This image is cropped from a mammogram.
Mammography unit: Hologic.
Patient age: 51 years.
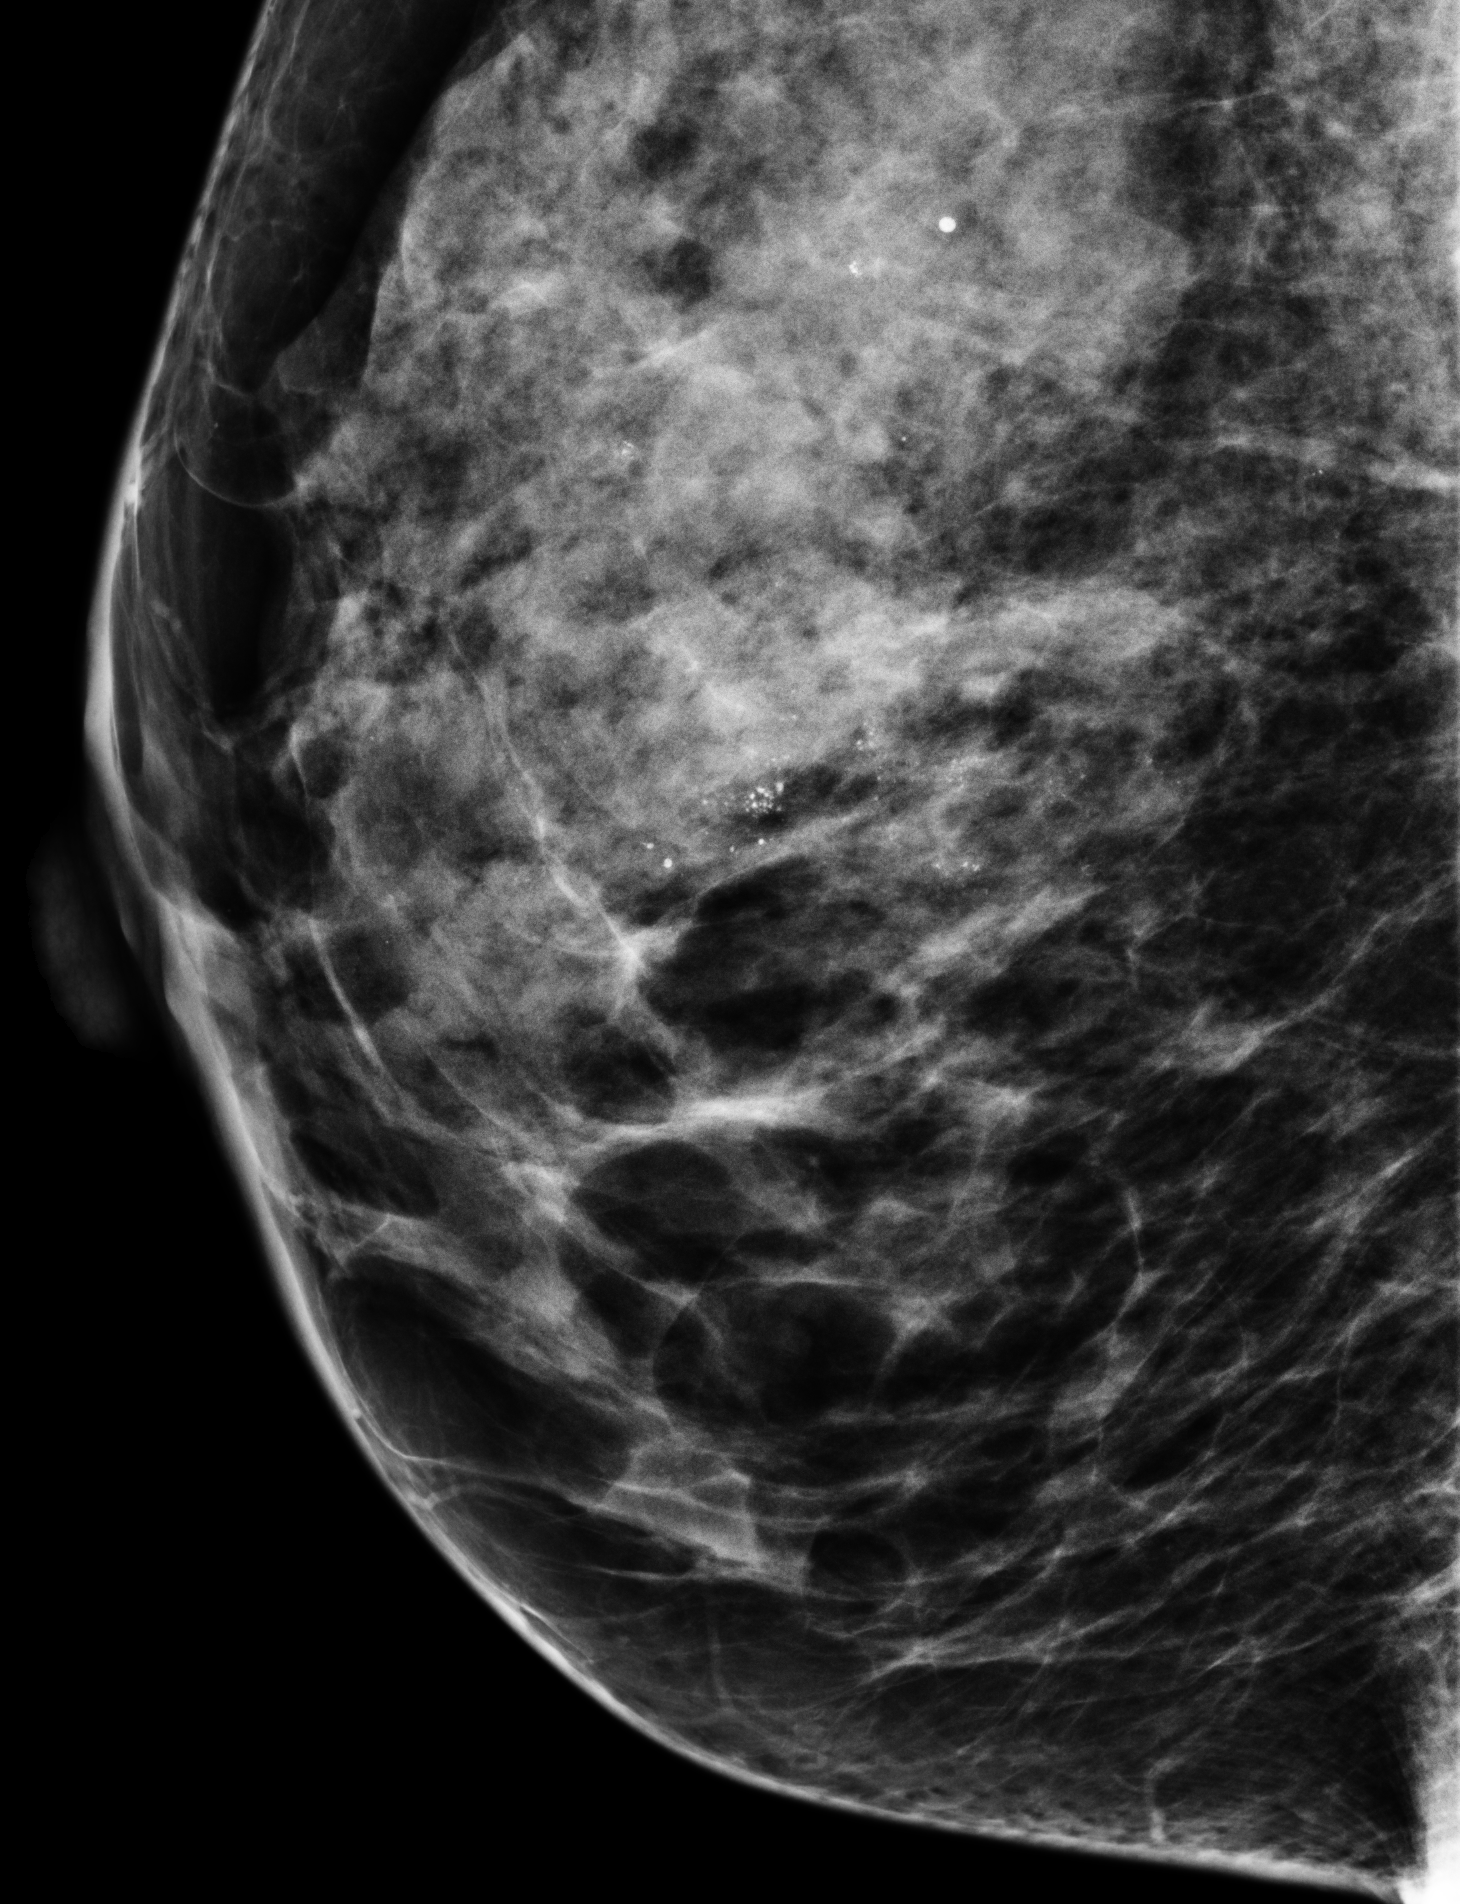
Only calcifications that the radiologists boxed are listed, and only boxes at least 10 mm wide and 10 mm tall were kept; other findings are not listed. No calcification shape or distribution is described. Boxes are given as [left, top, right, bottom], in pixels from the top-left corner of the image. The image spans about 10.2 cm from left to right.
In the image, one box marks microcalcifications, at [653, 706, 1210, 933].
The box measures about 39 x 16 mm (width x height).